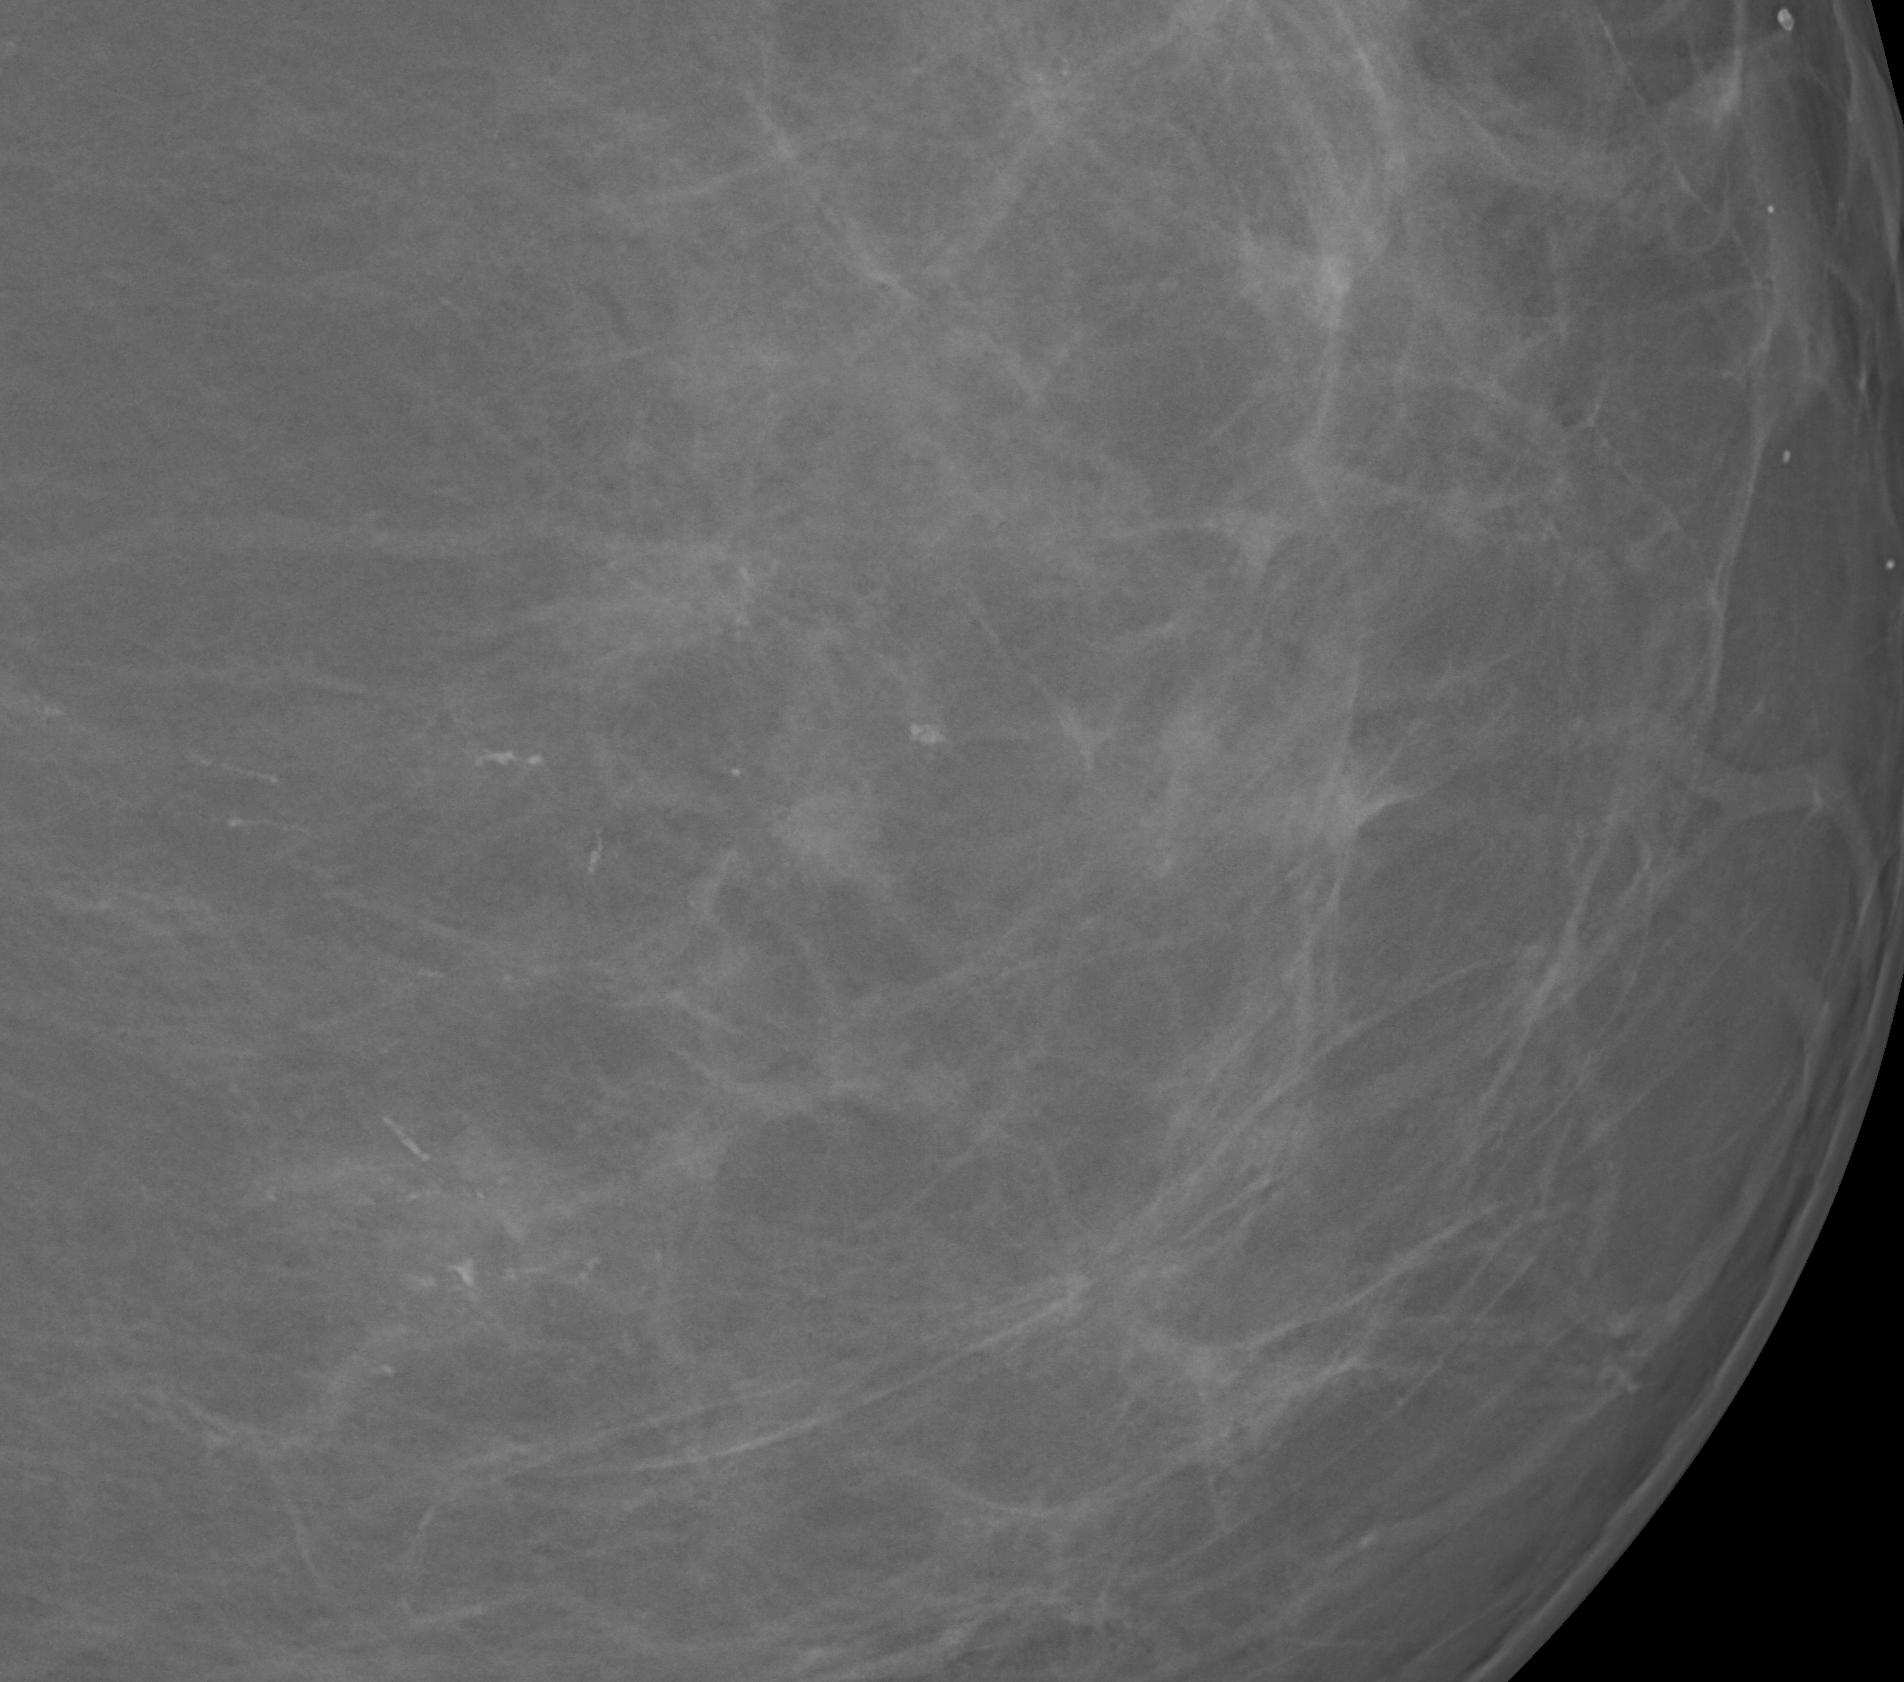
Cropped detail of a digital mammogram.
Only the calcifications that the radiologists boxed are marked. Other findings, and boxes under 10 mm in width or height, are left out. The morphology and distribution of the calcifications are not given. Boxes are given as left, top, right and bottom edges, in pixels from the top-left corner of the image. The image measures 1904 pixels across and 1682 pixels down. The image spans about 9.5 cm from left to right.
In the image, one box marks microcalcifications, at (left=159, top=738, right=699, bottom=1410).
Size of the box: about 27 x 34 mm (width x height).